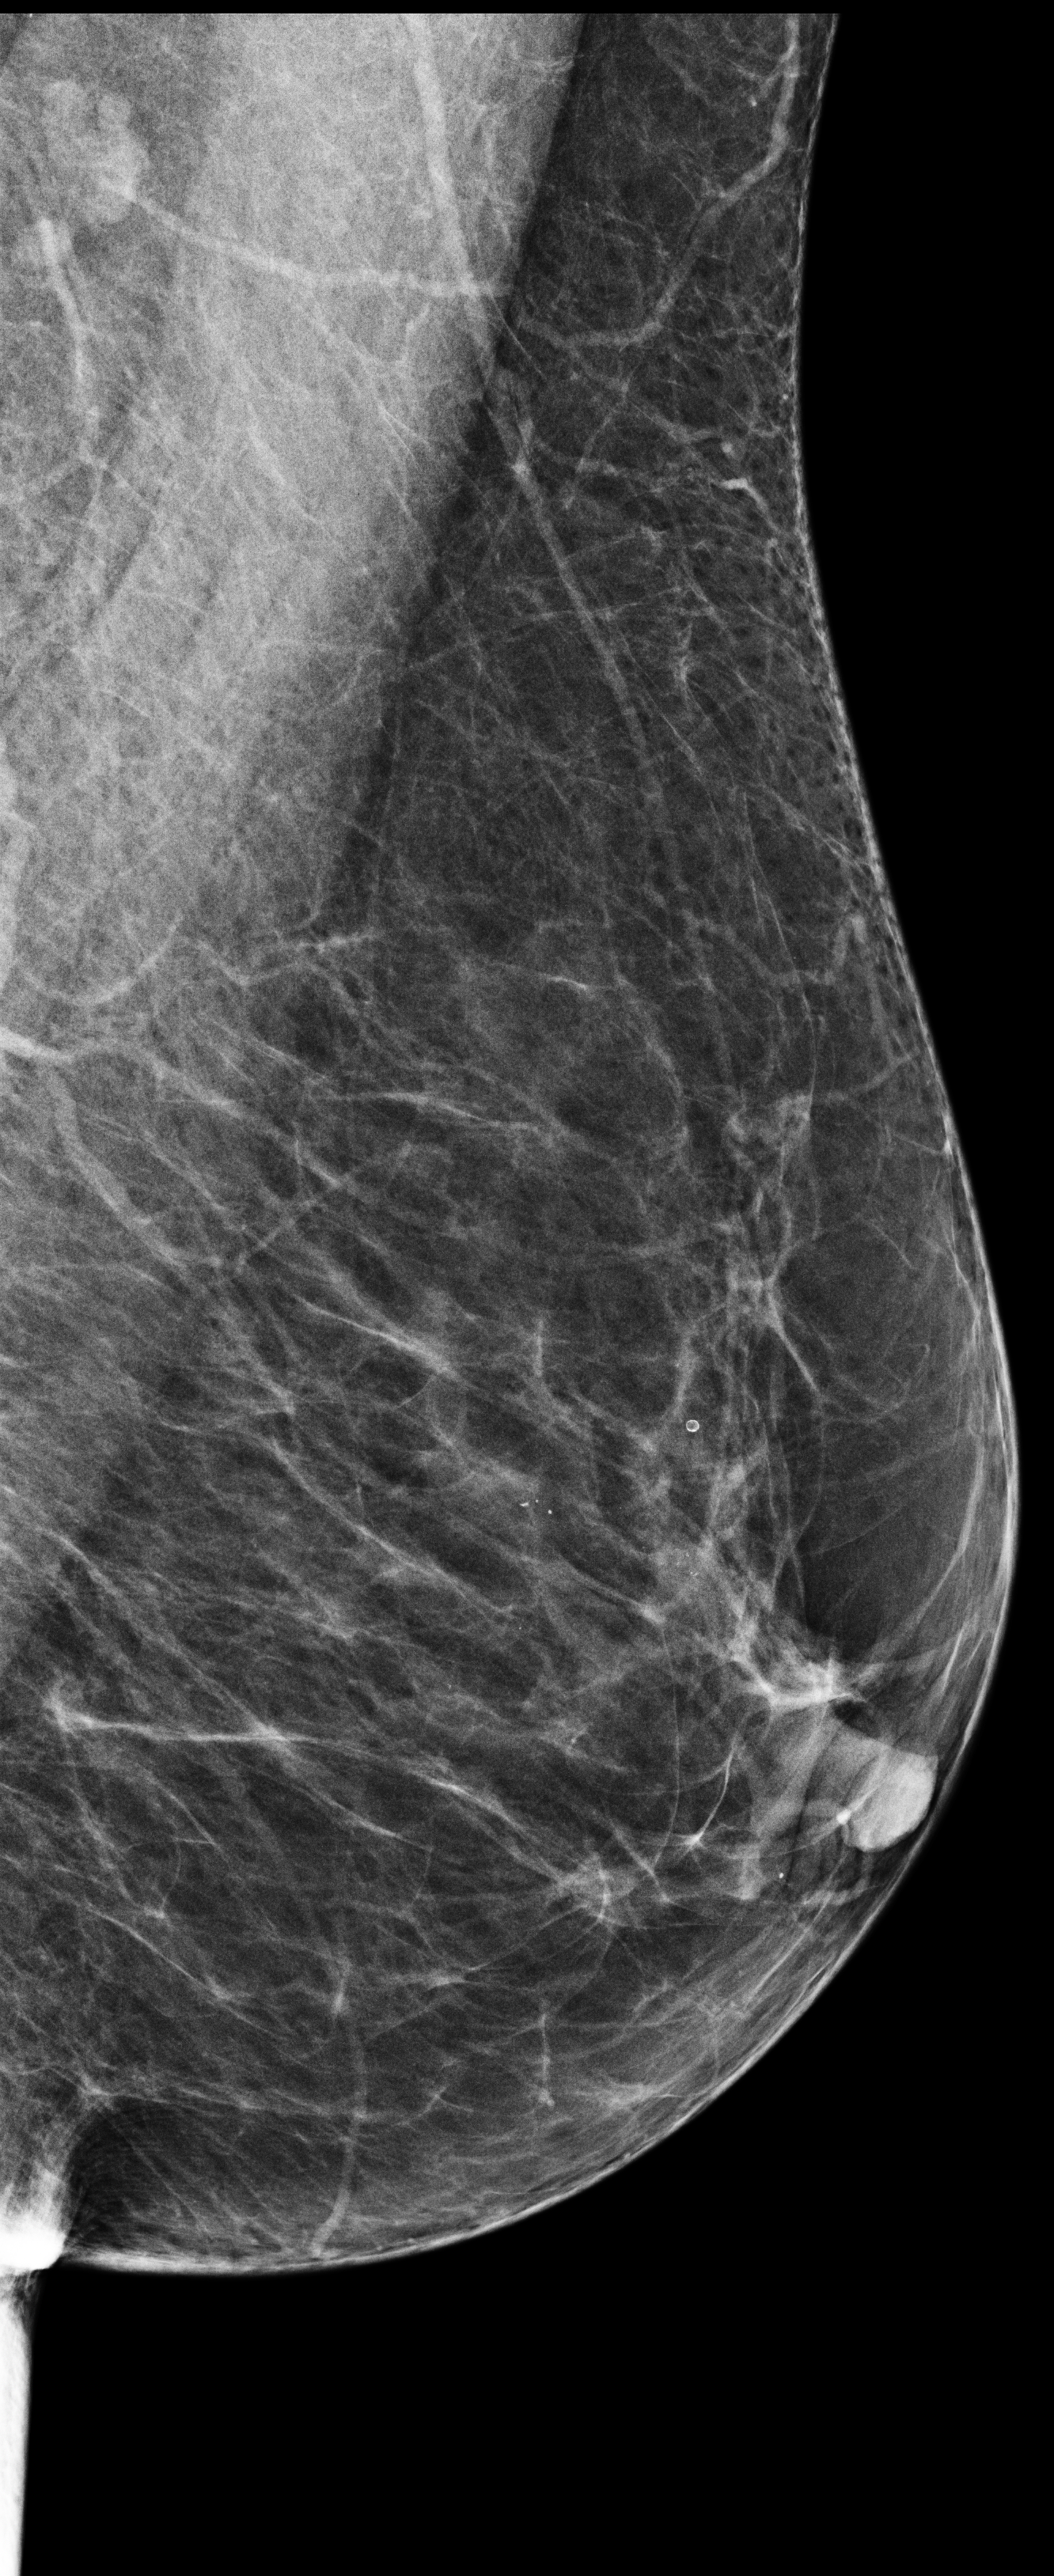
This is the mediolateral oblique view of the left breast.
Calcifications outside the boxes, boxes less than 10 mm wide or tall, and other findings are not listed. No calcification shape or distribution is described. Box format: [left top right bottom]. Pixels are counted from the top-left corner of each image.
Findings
In image 1, one box marks microcalcifications, at [639 1515 760 1646].
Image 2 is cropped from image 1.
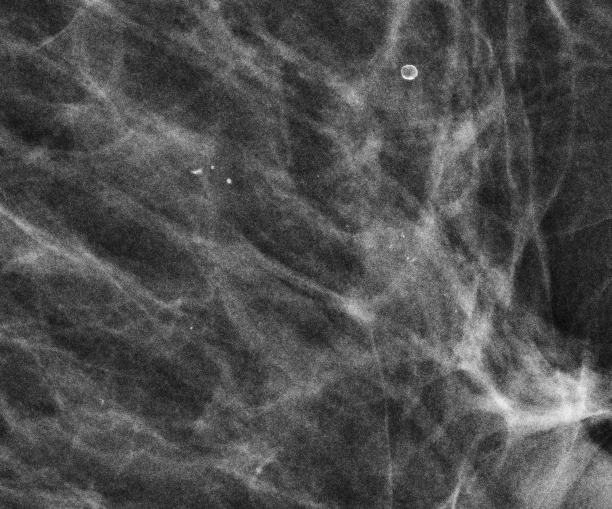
Marked in image 2: microcalcifications, at [342 185 495 350].